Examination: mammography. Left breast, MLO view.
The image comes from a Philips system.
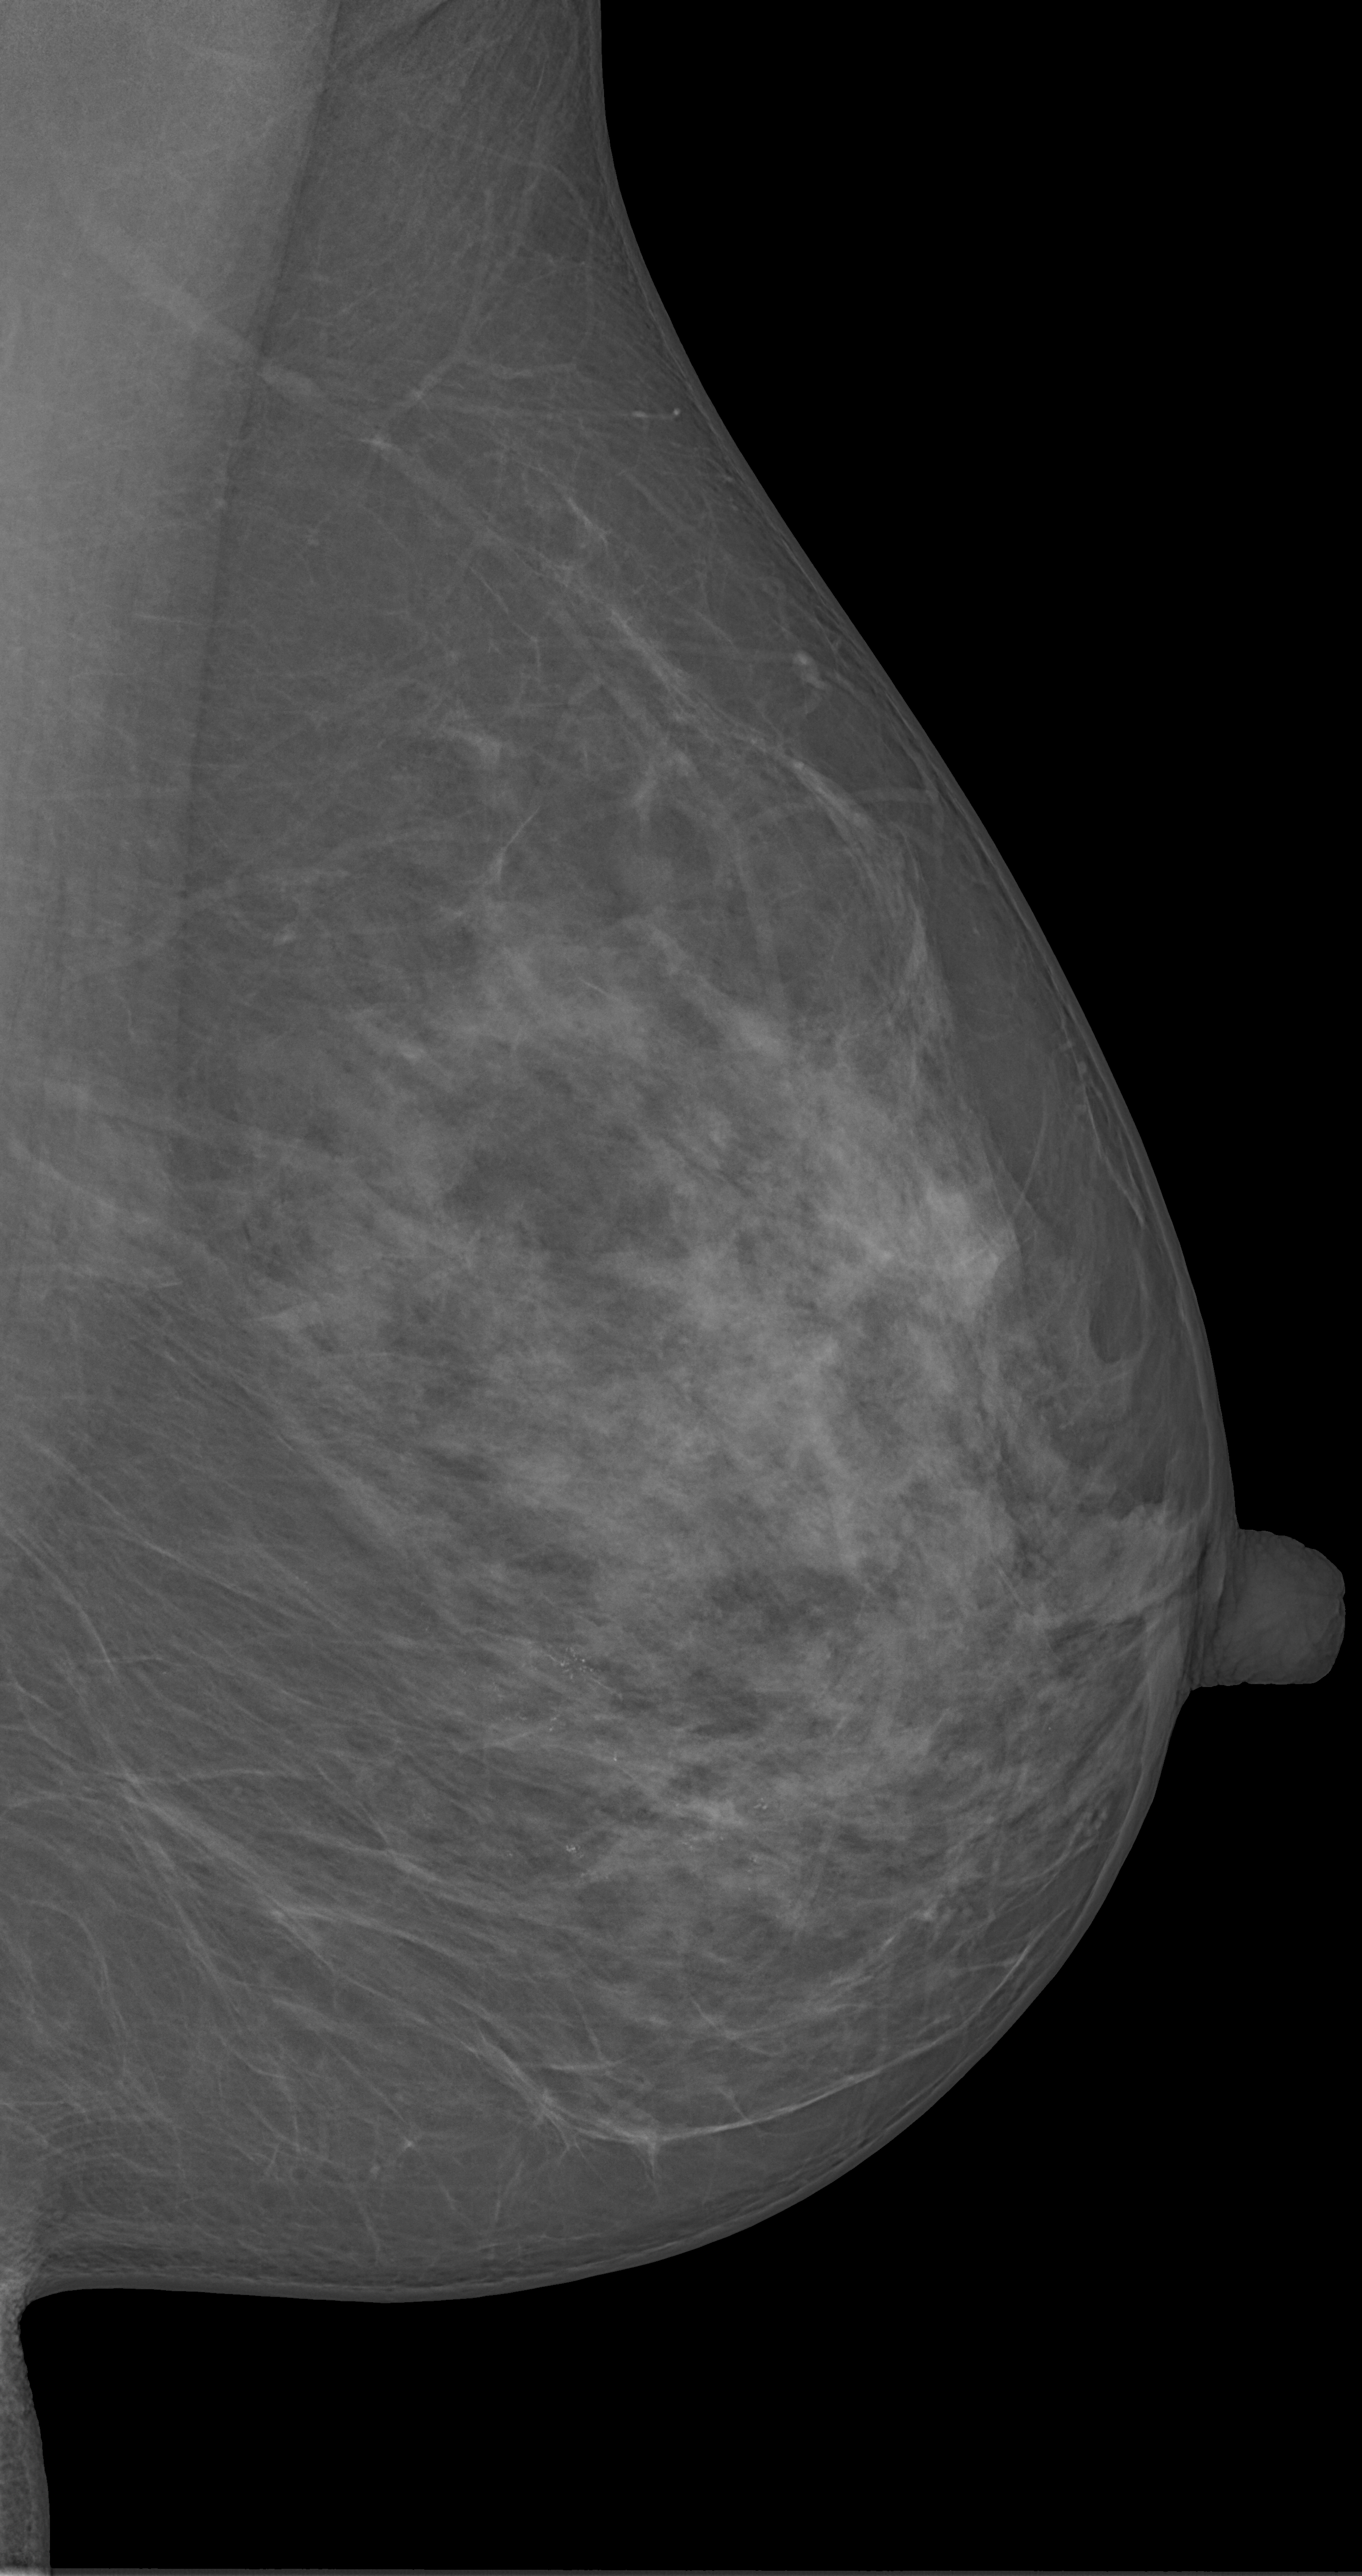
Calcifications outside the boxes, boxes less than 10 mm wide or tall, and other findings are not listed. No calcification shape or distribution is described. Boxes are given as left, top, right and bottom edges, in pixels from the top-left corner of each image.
Marked in image 1: calcifications, at (left=471, top=1610, right=836, bottom=1906).
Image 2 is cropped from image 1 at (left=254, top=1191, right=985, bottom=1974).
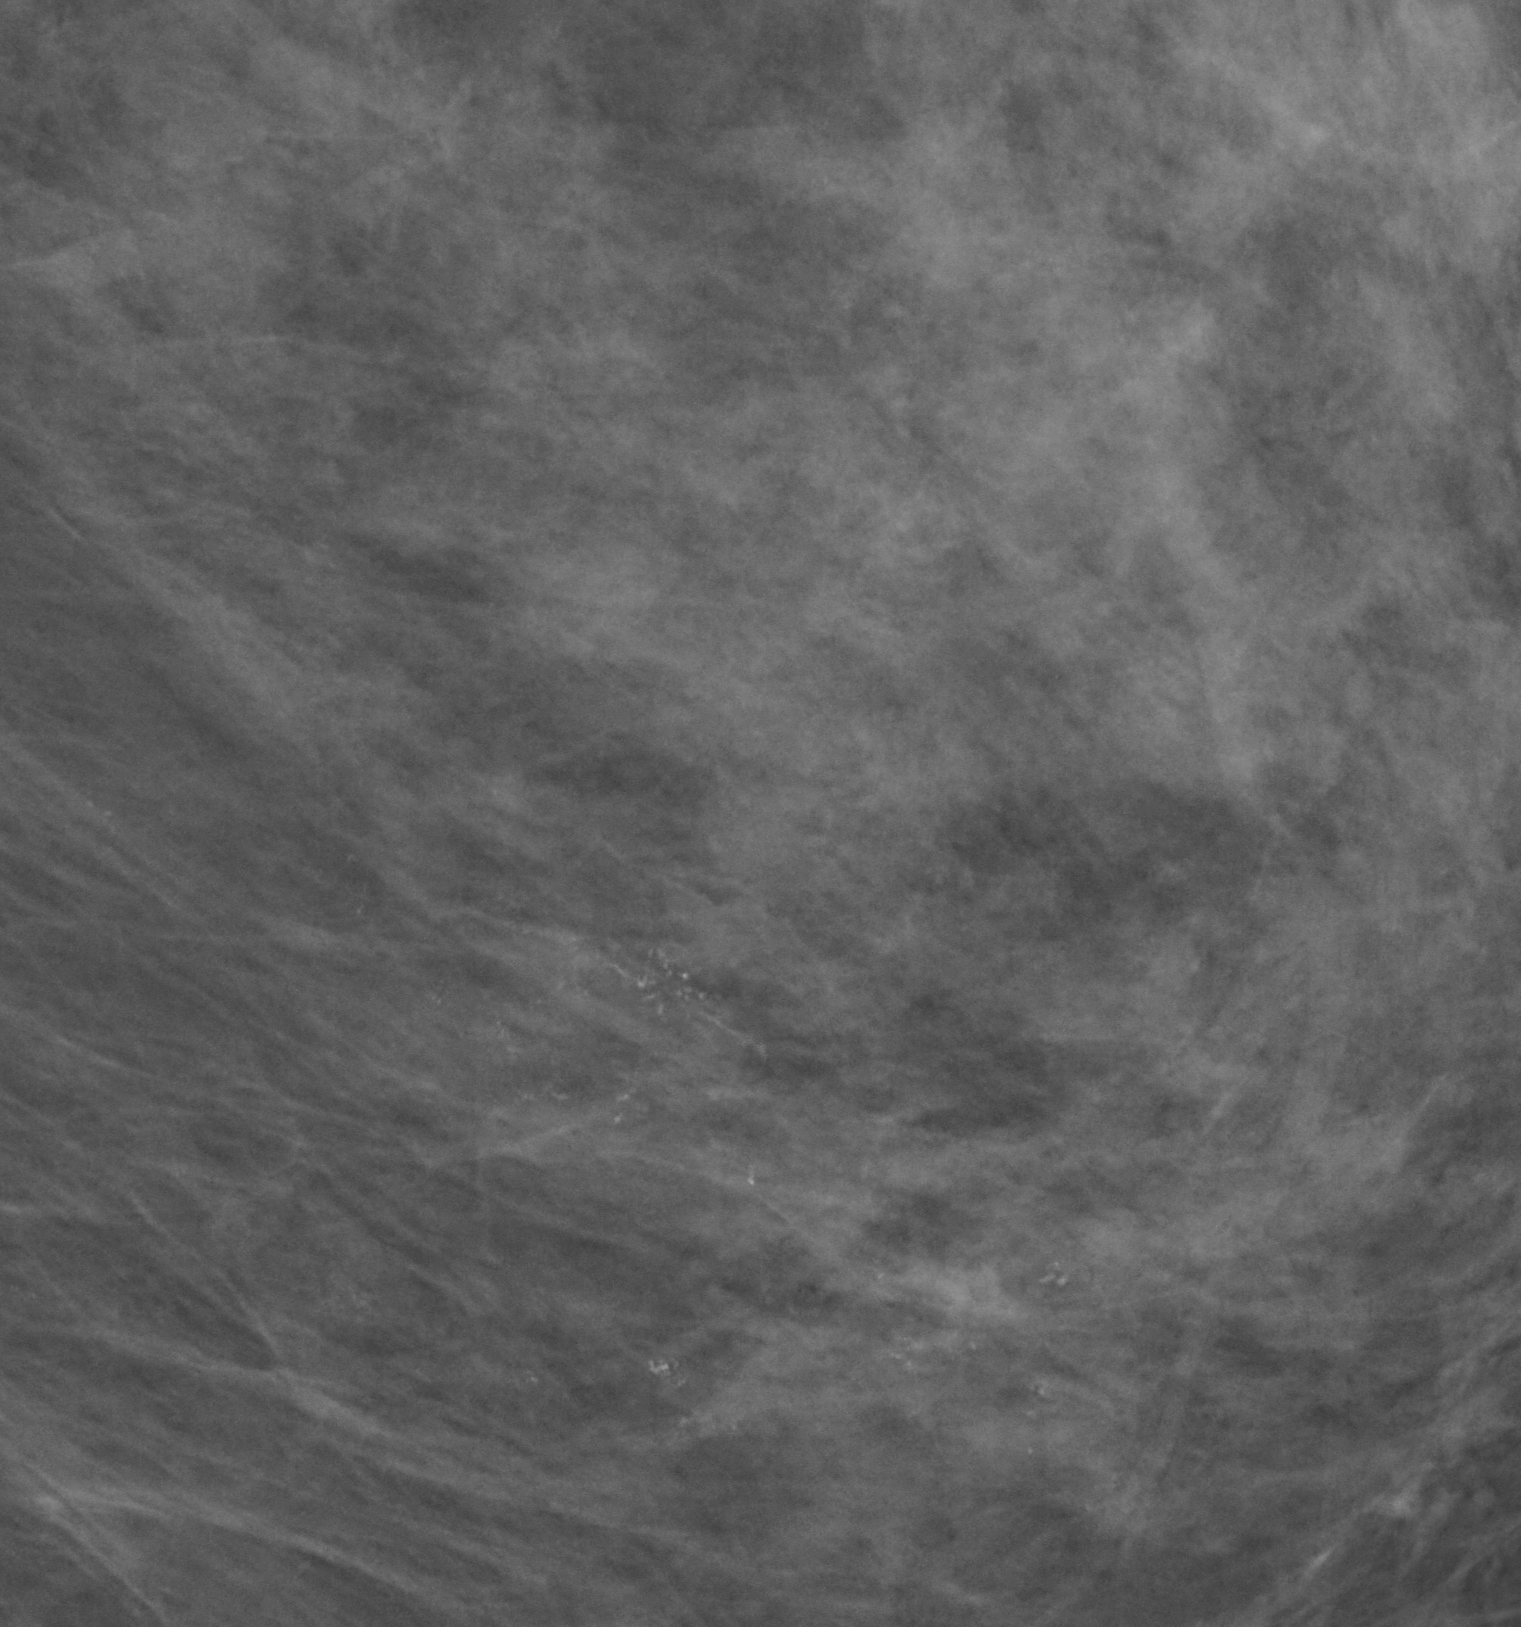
In image 2, the box around the marked calcifications lies at (left=451, top=870, right=1210, bottom=1487).